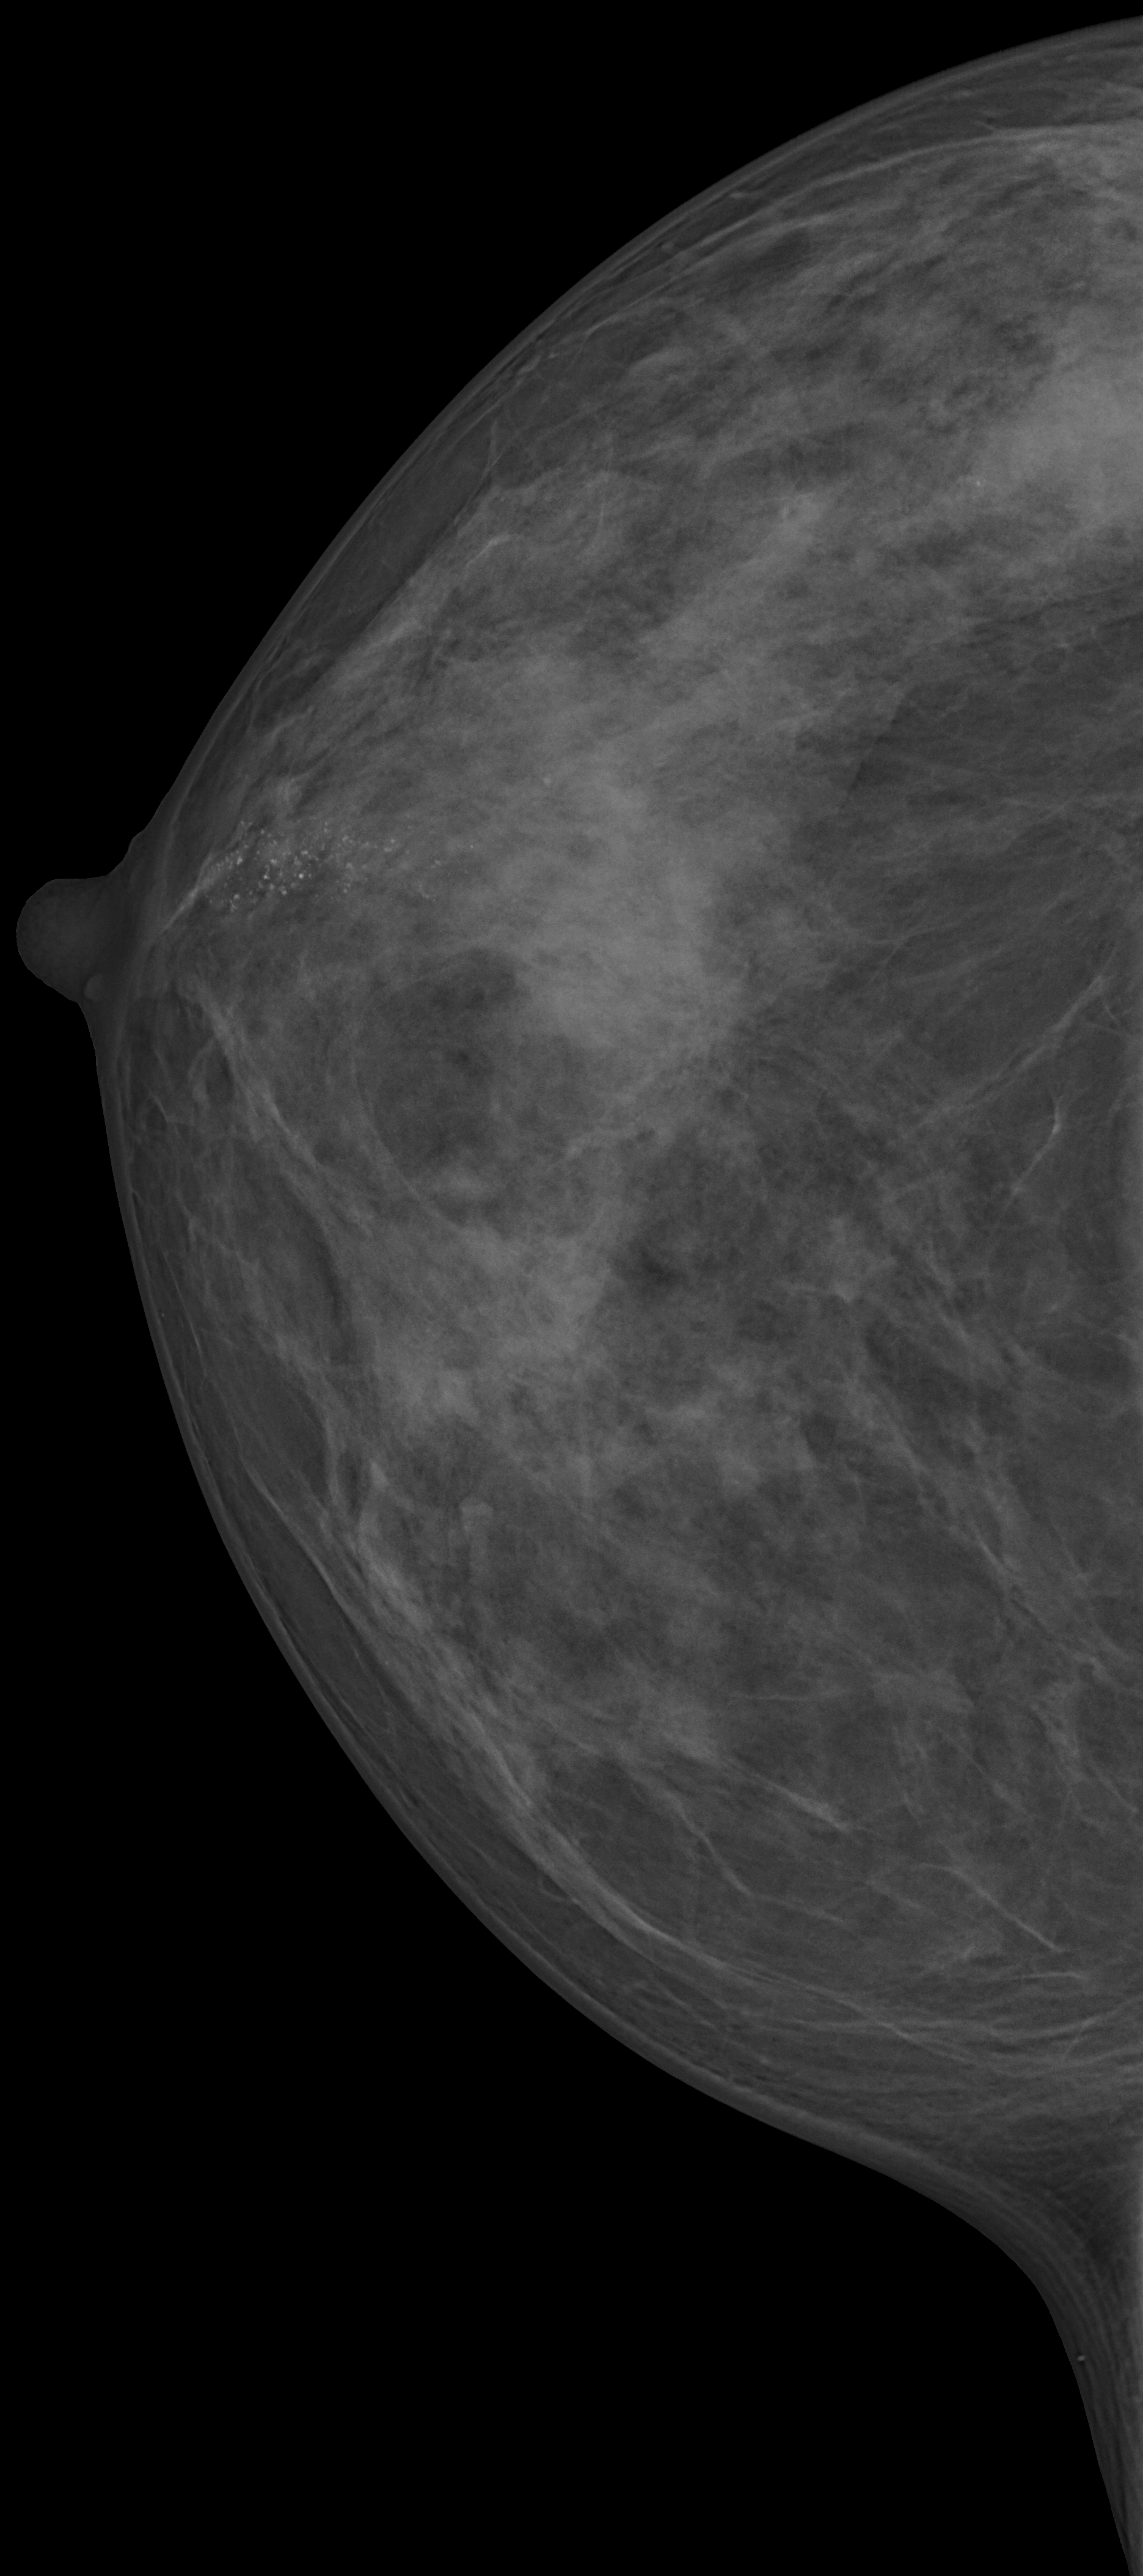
This is the craniocaudal view of the right breast.
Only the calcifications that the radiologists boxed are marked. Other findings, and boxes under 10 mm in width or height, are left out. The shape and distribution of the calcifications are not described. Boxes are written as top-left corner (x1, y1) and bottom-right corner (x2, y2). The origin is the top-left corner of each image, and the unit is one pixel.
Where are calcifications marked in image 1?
The radiologists marked calcifications in image 1: (x1=161, y1=805, x2=508, y2=945).
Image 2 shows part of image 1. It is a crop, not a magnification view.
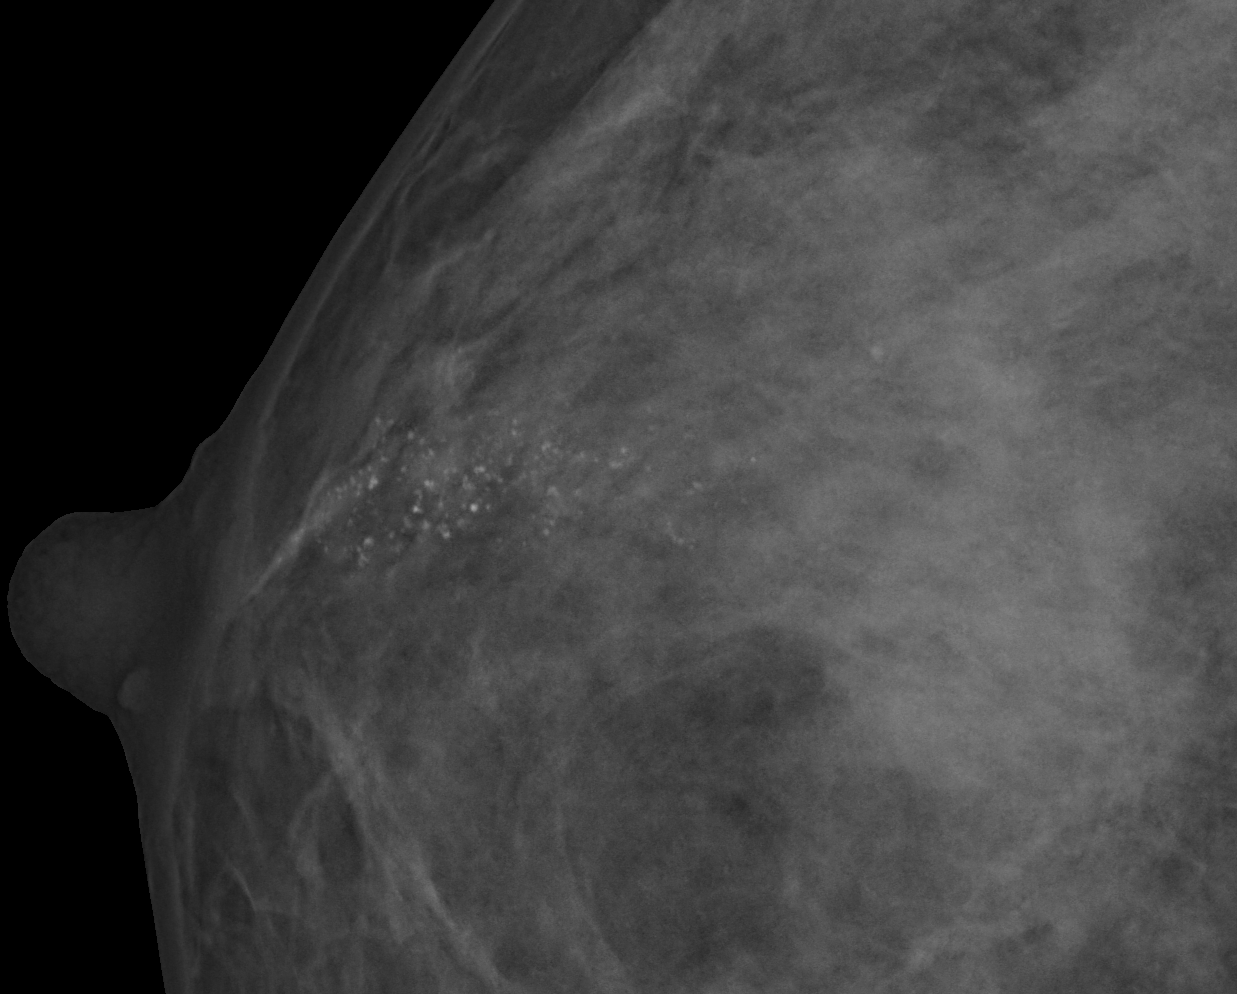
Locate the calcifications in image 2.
Within this crop (image 2) the box around the marked calcifications lies at (x1=244, y1=391, x2=813, y2=621).